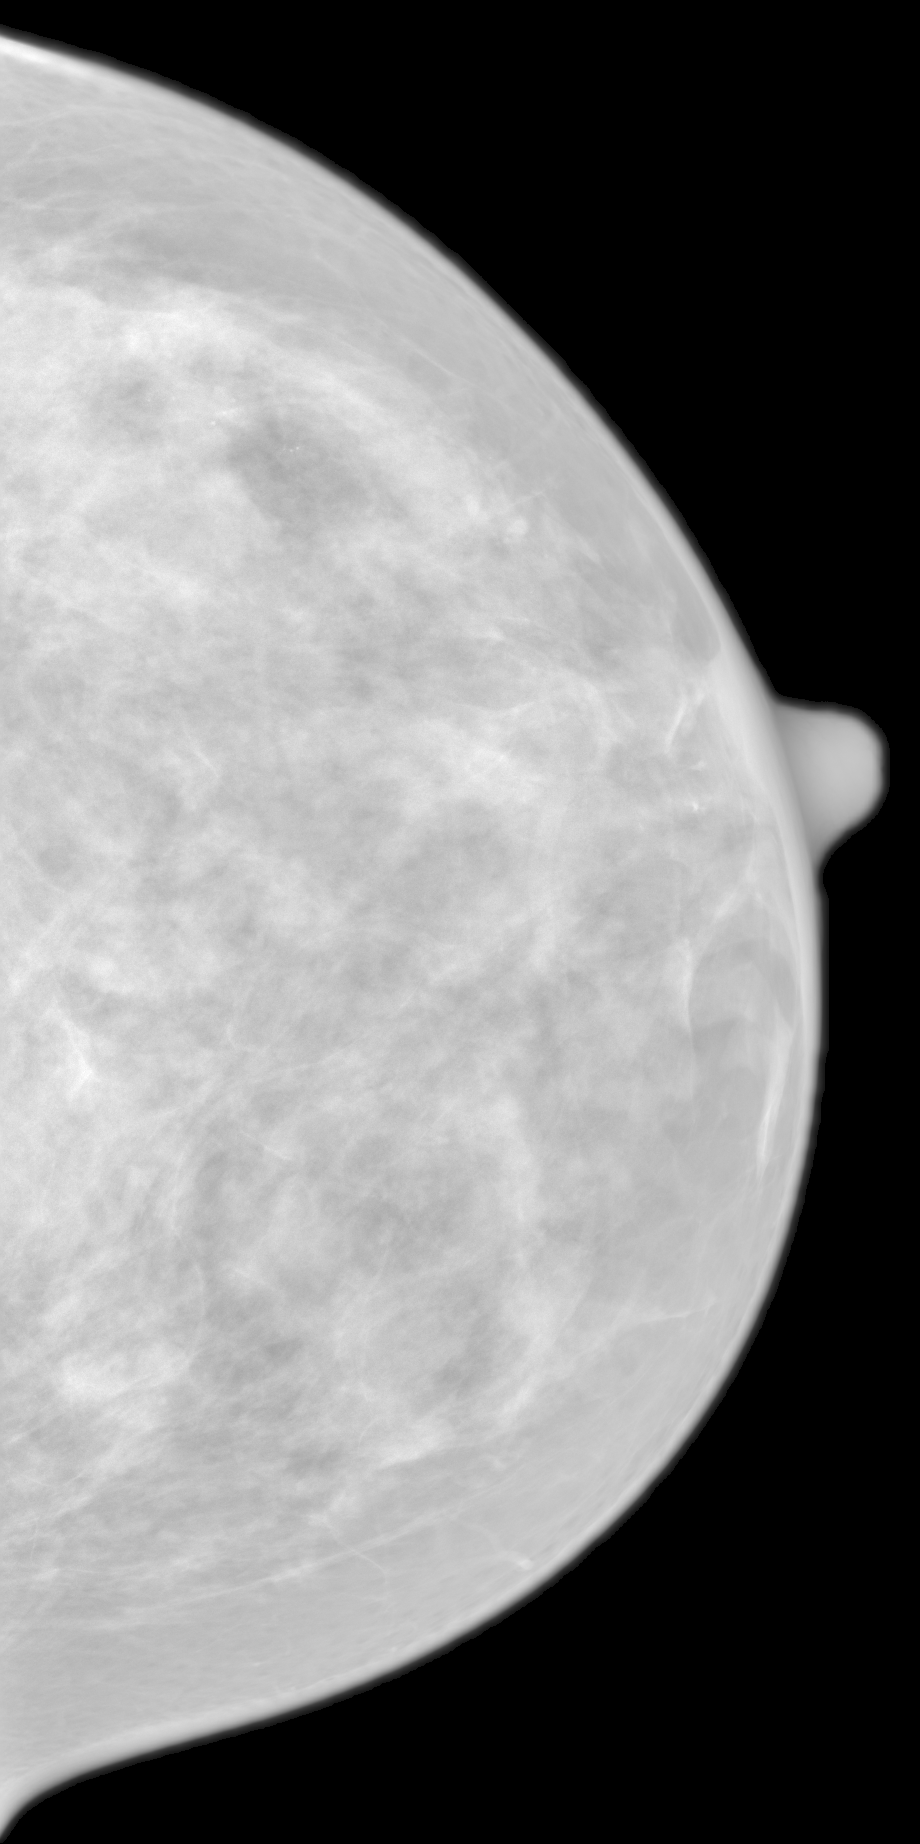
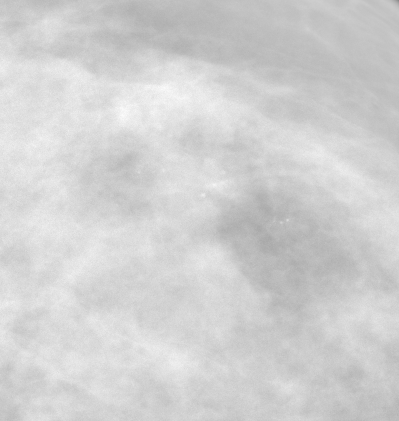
Mammogram of the left breast, craniocaudal view.
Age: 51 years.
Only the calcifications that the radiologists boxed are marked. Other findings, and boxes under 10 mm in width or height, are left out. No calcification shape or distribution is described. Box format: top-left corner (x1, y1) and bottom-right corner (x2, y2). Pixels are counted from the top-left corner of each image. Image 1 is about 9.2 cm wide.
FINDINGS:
Marked in image 1: calcifications, at (x1=130, y1=341, x2=319, y2=472).
The box measures about 19 x 13 mm (width x height).
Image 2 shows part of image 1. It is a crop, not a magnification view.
The marked calcifications lie within (x1=120, y1=113, x2=309, y2=244) in image 2.